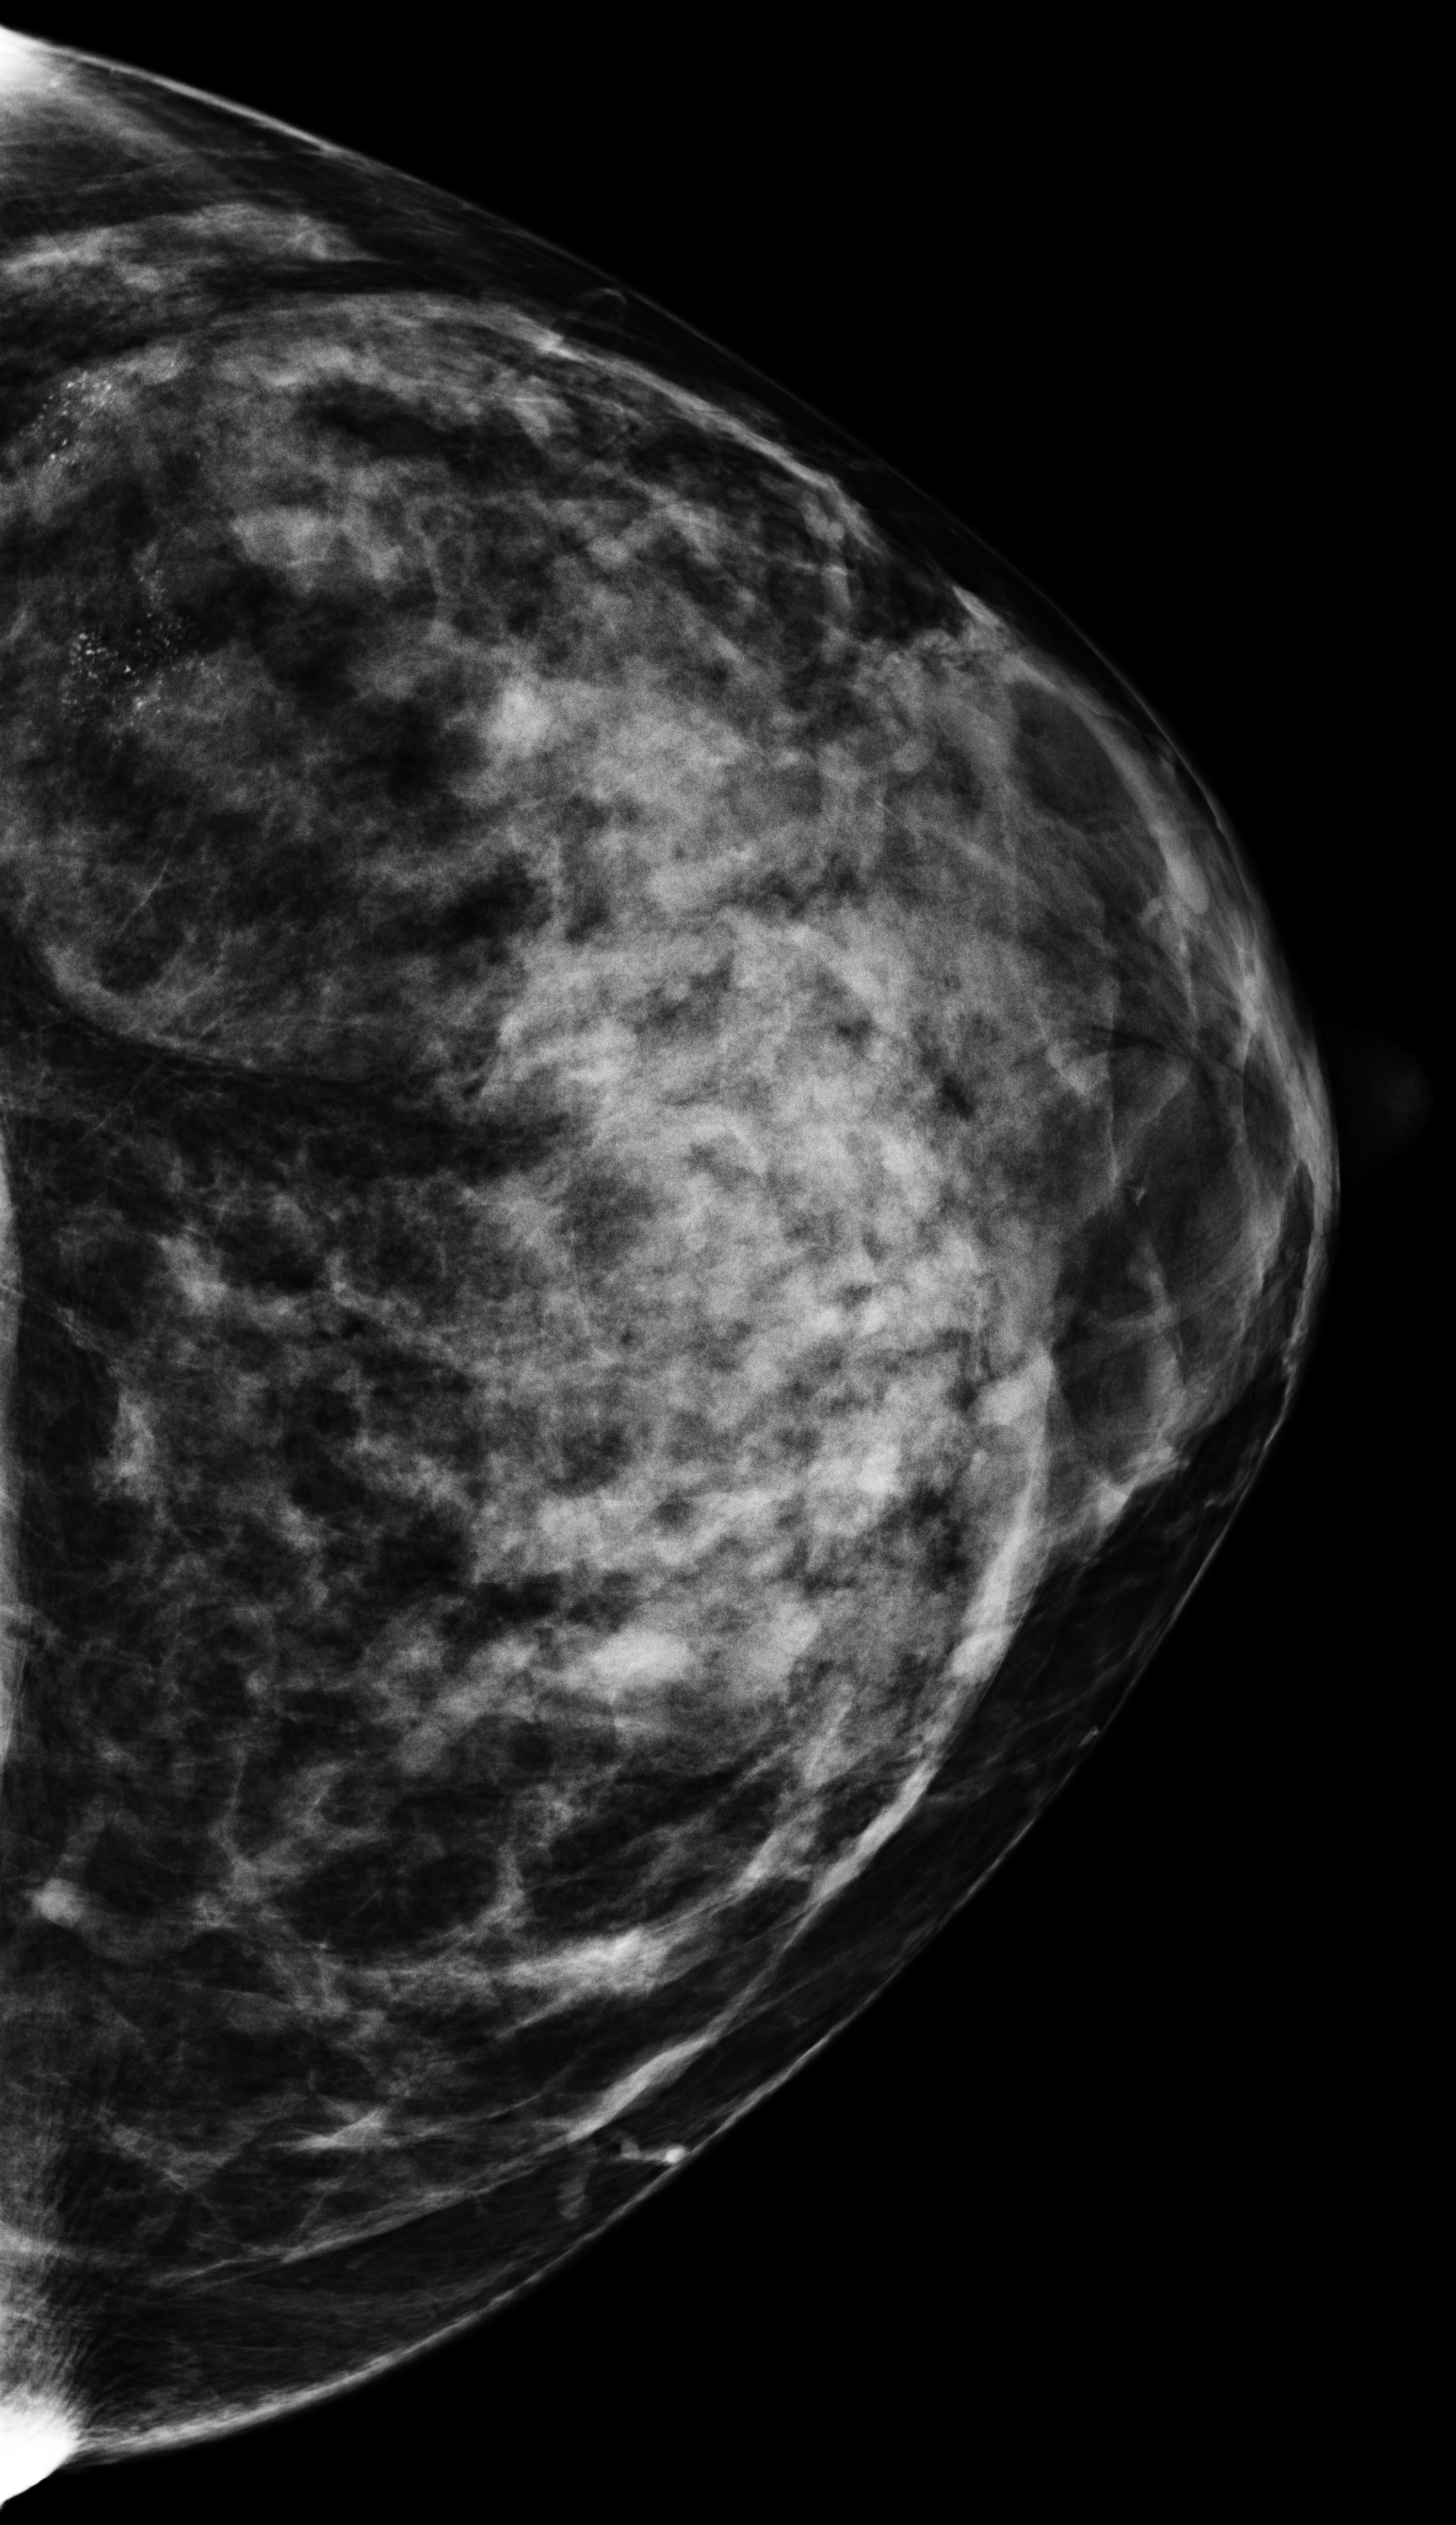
Mammogram of the left breast, CC view.
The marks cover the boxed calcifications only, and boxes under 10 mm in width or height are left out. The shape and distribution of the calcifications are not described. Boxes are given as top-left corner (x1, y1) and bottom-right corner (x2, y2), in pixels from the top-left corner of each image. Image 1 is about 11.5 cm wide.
The radiologists marked microcalcifications in image 1: (x1=0, y1=356, x2=245, y2=776).
Size of the box: about 19 x 33 mm (width x height).
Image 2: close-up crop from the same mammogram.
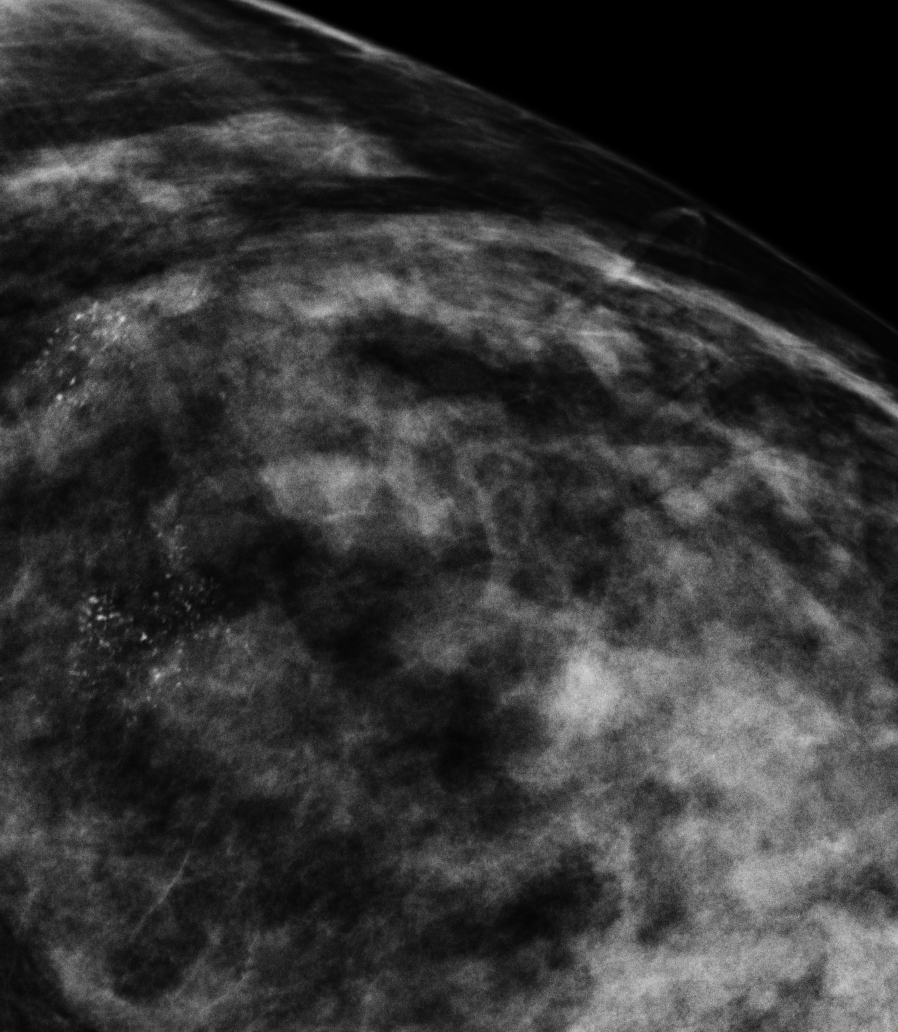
The radiologists marked microcalcifications in image 2: (x1=0, y1=284, x2=276, y2=757).